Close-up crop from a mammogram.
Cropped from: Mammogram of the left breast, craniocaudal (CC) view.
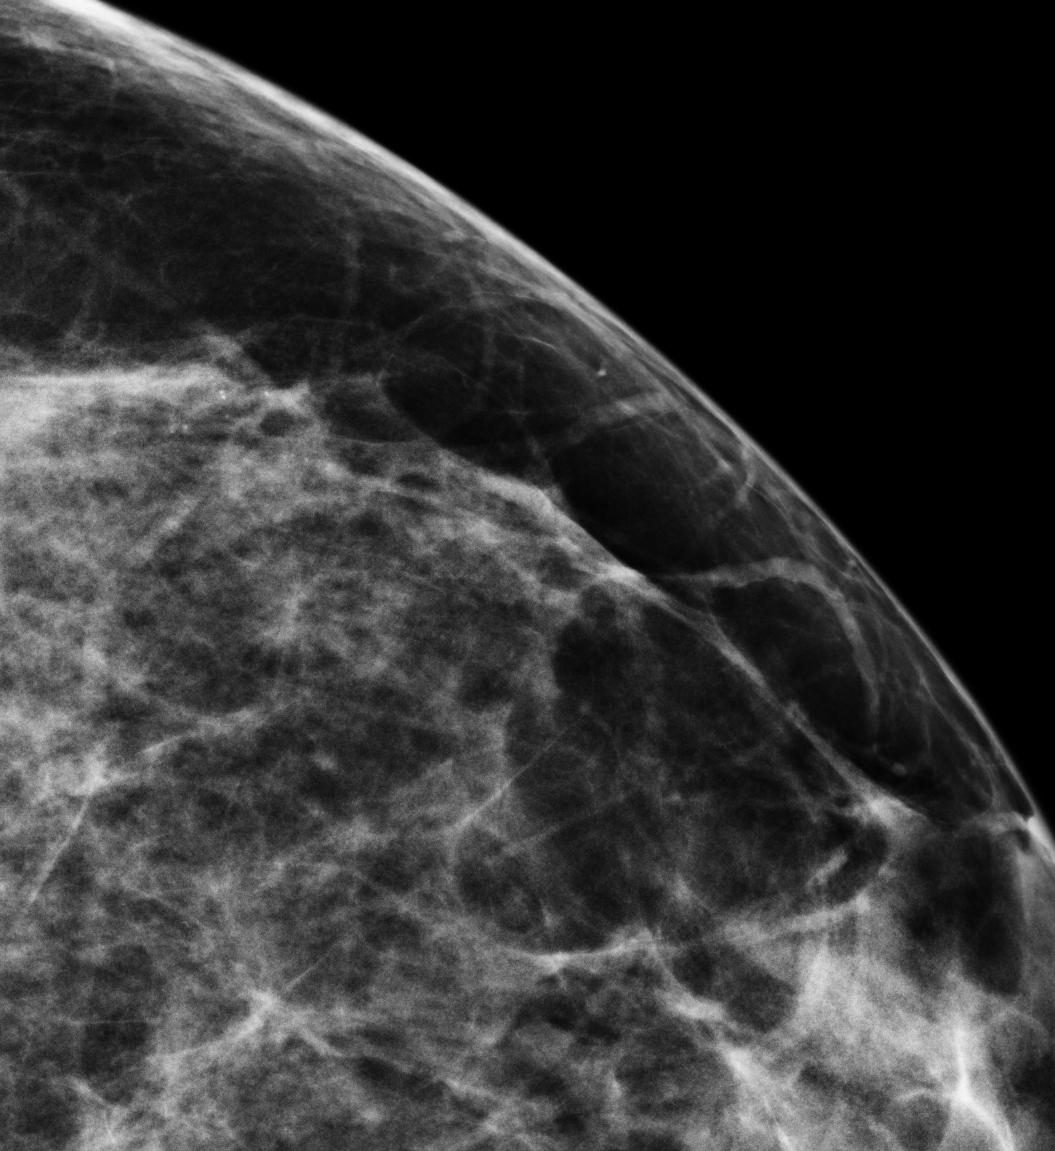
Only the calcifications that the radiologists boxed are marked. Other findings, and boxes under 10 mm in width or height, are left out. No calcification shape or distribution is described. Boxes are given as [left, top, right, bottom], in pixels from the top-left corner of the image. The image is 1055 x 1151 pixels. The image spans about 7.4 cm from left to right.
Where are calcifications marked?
Microcalcifications are marked (one box): [93, 327, 412, 520].
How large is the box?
The box measures about 22 x 14 mm (width x height).